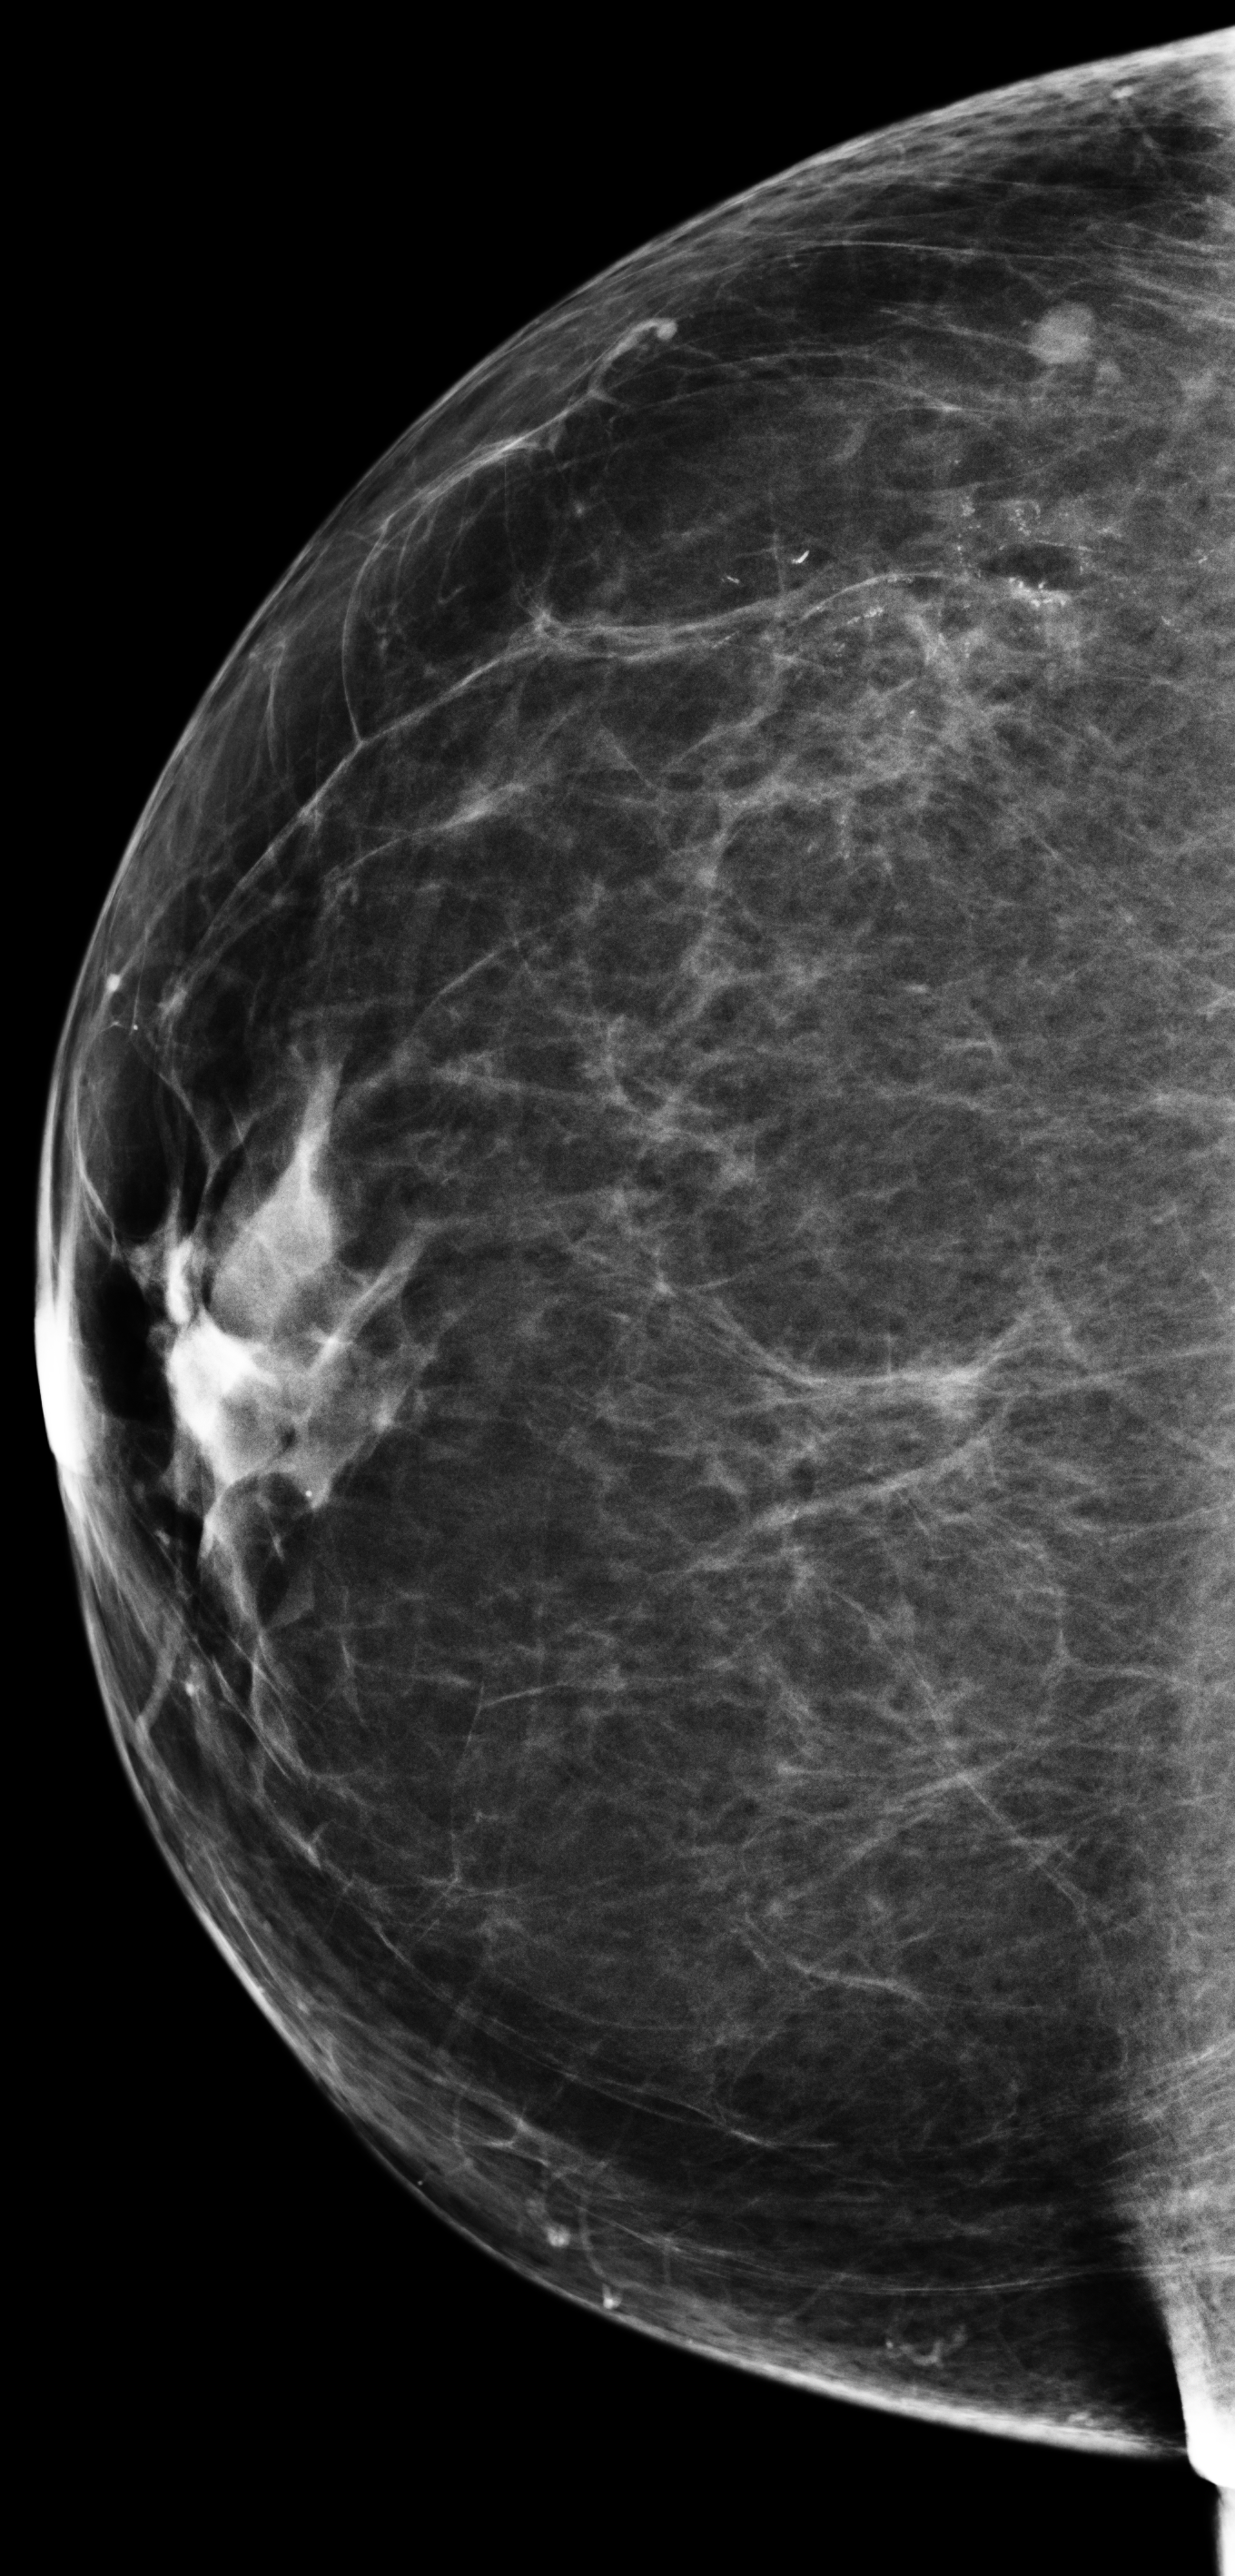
Right craniocaudal (CC) mammogram.
The image comes from a Hologic system.
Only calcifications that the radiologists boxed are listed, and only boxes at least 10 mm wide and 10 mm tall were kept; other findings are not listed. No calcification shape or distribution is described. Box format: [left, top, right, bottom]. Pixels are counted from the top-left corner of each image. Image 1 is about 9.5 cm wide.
The radiologists marked calcifications in image 1: [695, 466, 1235, 768].
Size of the box: about 42 x 23 mm (width x height).
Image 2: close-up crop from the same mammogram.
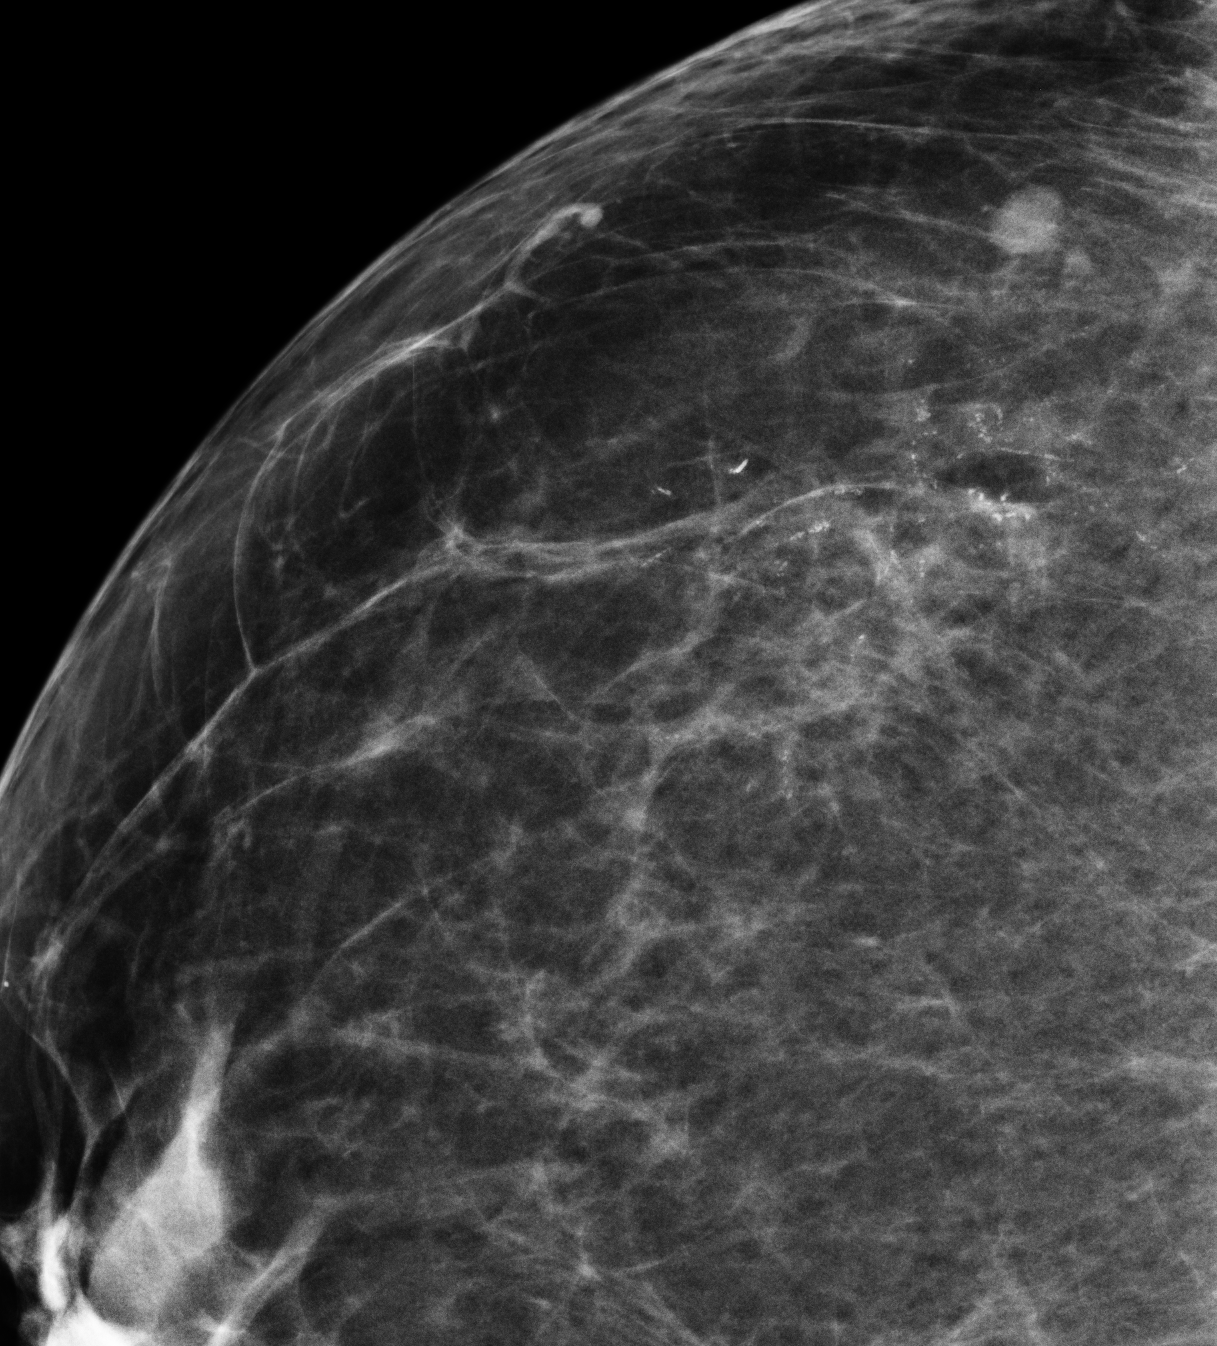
Calcifications are marked in image 2 (one box): [622, 366, 1217, 698].